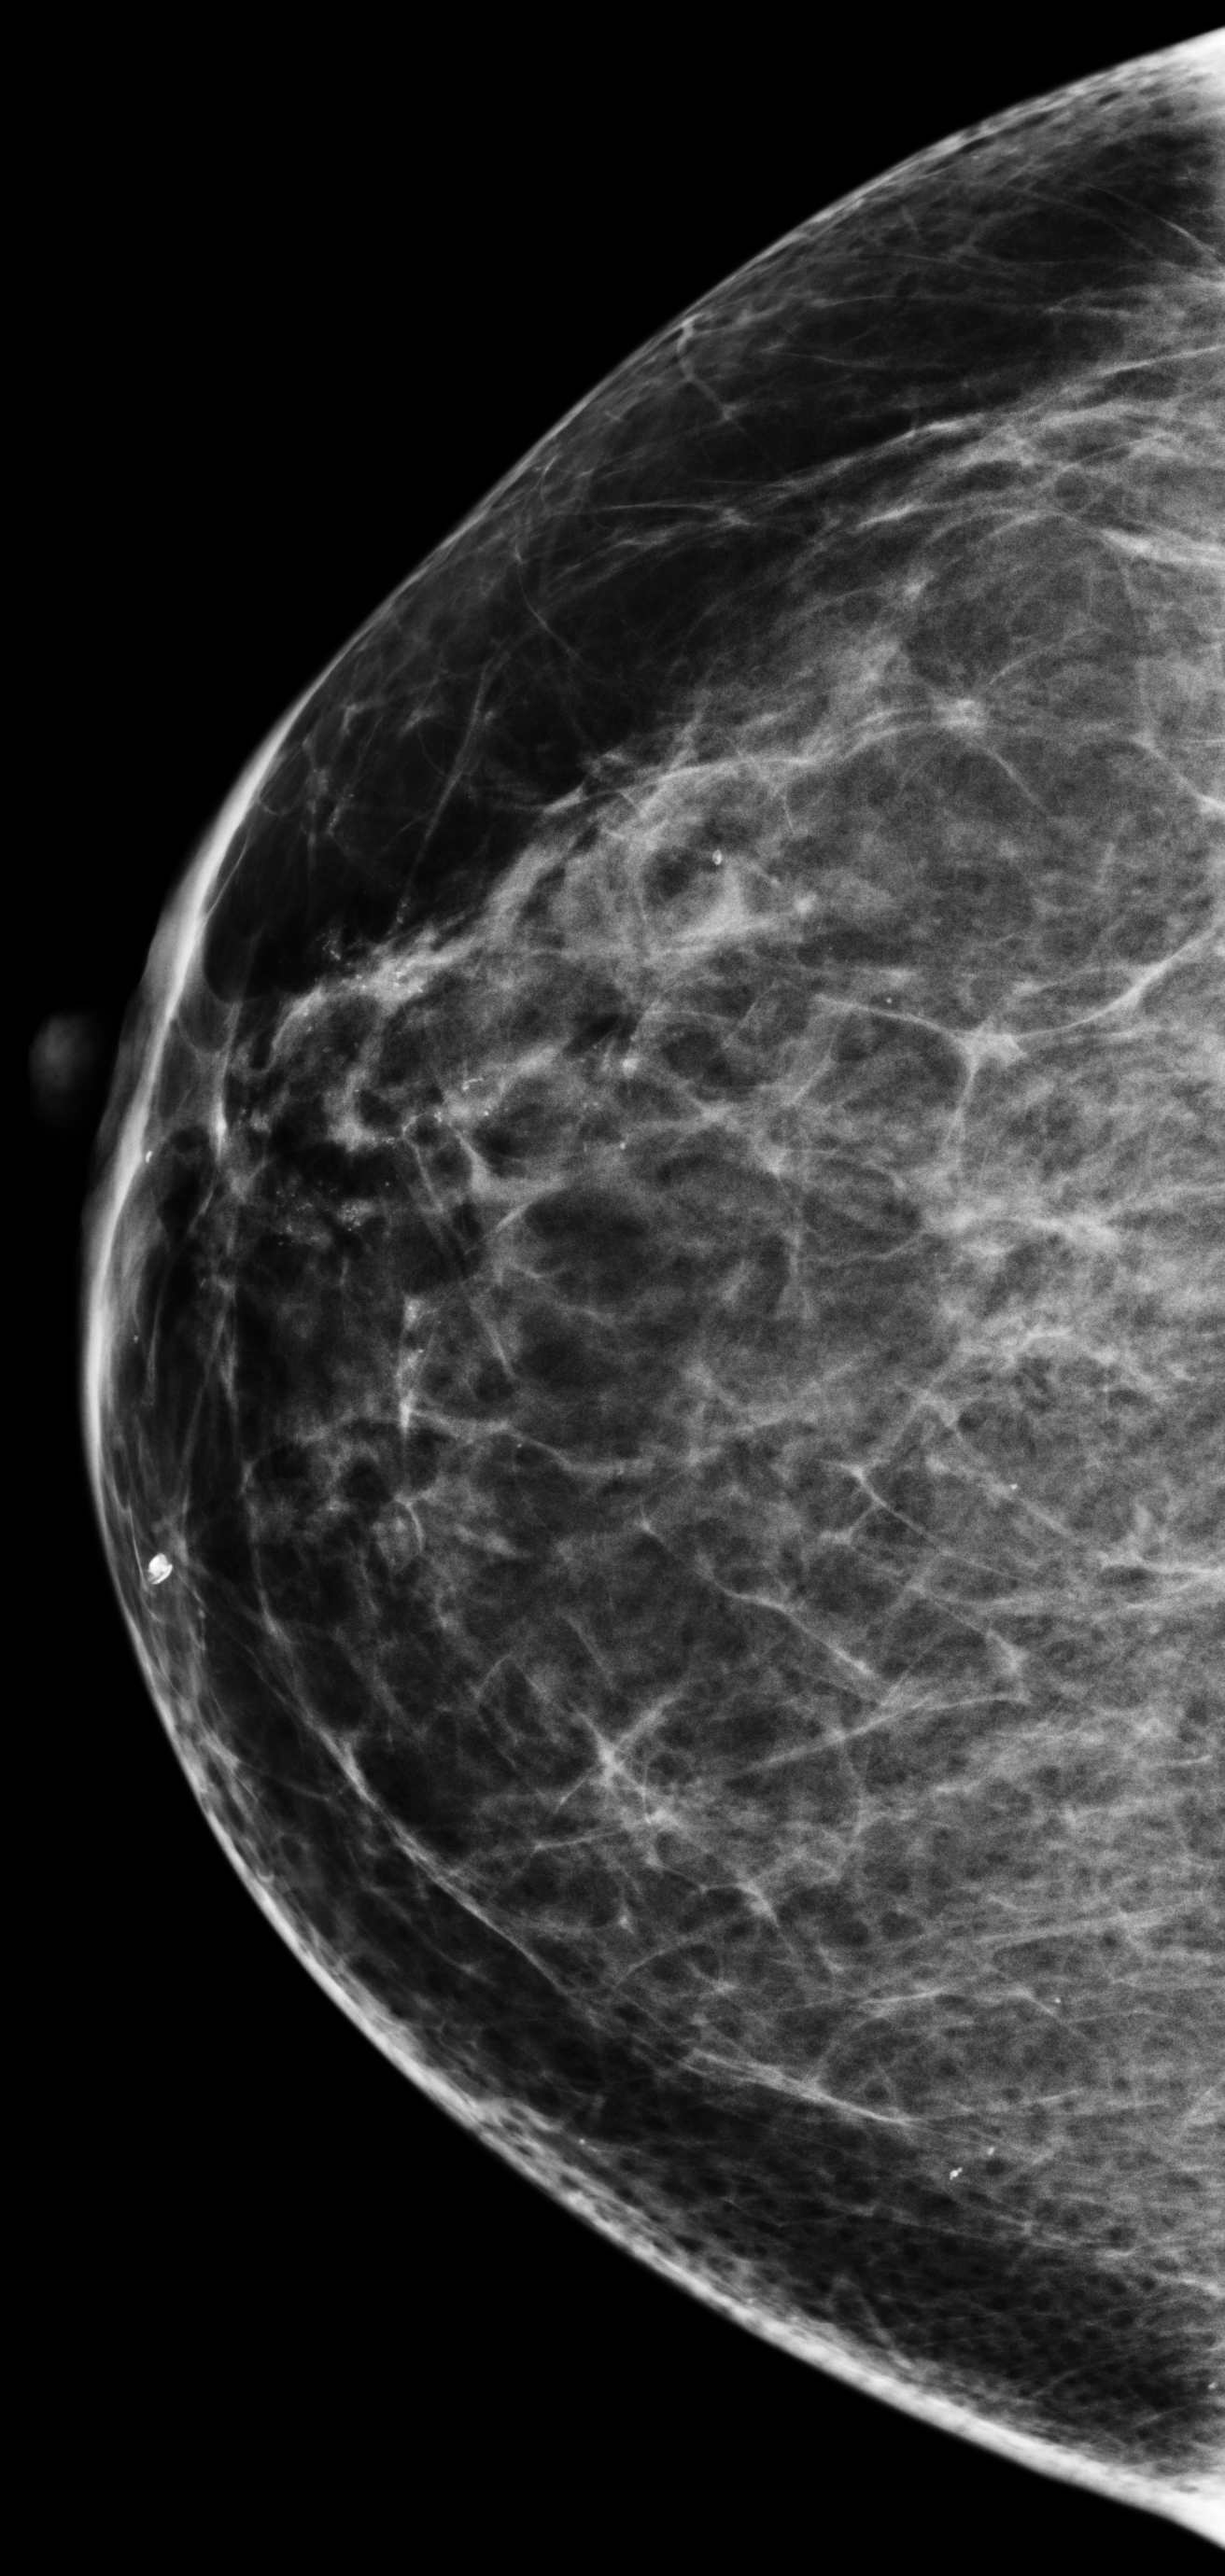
Examination: mammography. Right breast, craniocaudal (CC) view.
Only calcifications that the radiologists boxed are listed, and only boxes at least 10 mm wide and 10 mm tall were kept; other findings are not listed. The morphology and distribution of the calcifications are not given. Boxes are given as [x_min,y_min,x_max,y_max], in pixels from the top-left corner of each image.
{"image": 1, "finding": "calcifications", "boxes": [[179,903,719,1466]]}
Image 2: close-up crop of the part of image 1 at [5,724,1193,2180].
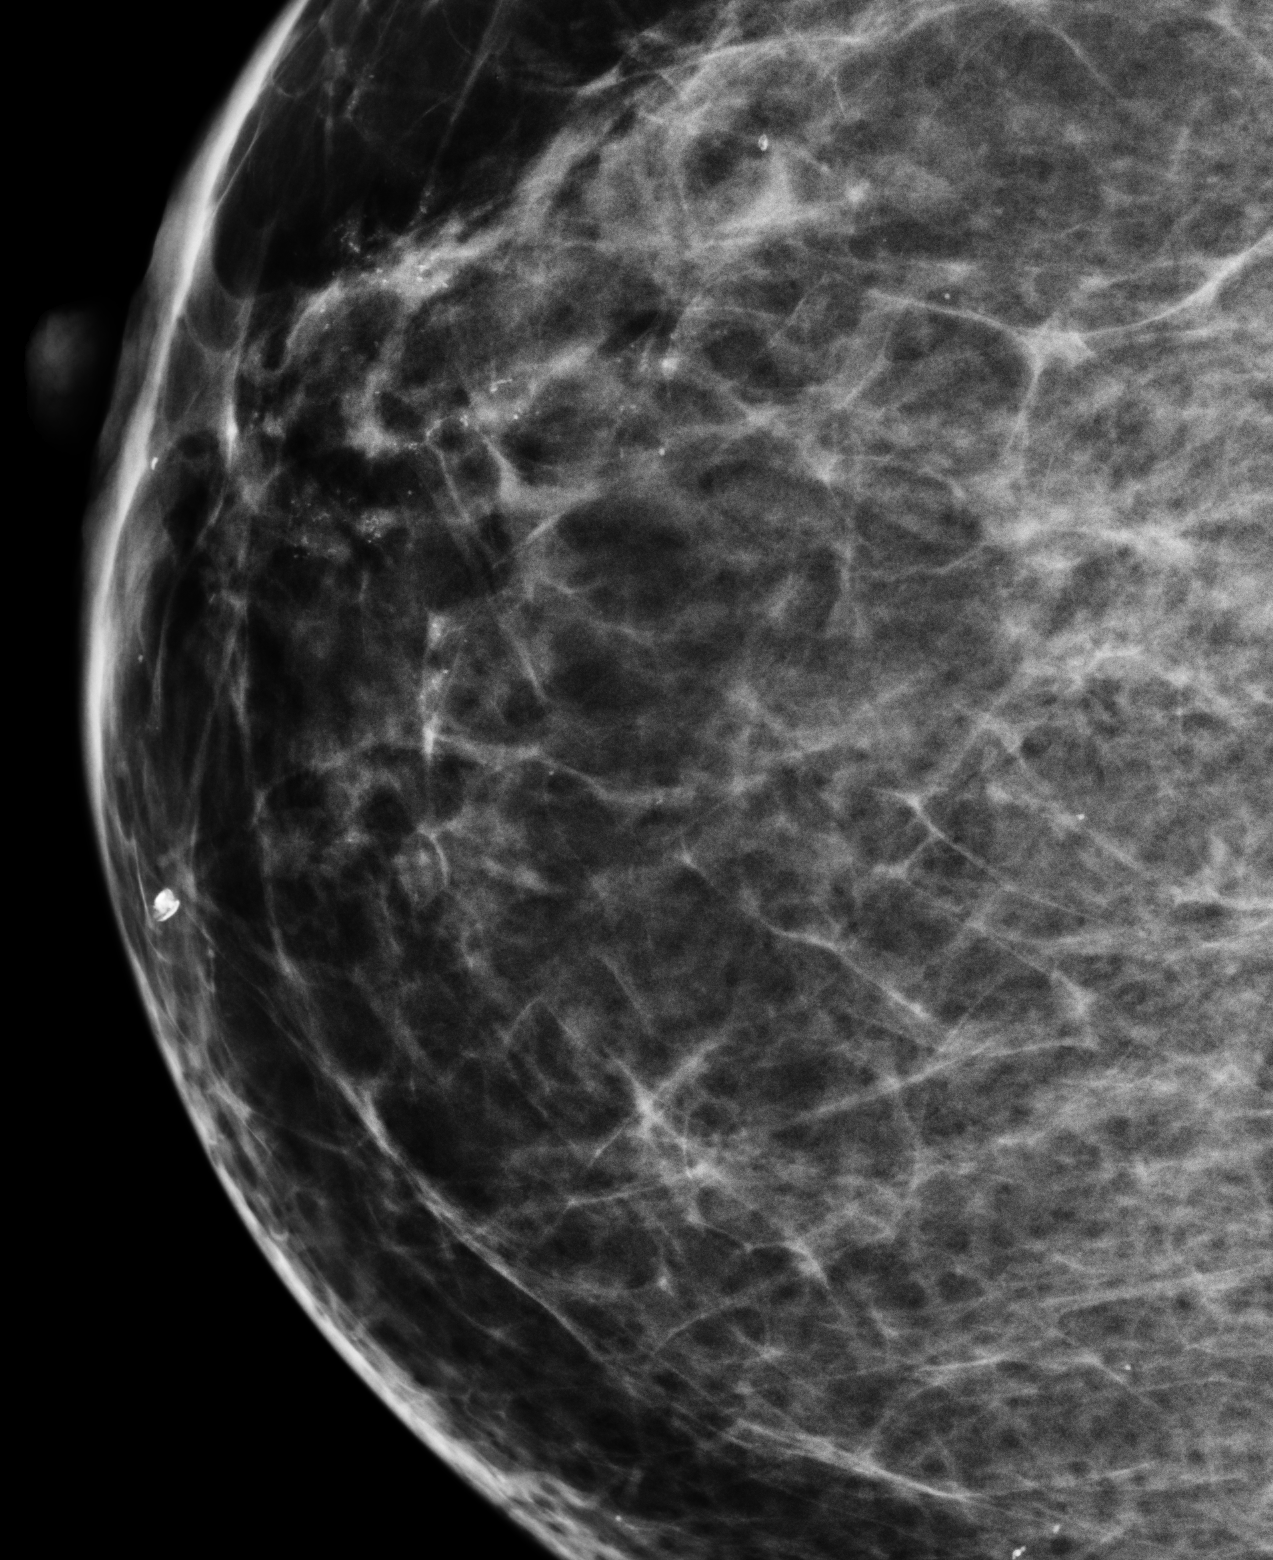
{"image": 2, "finding": "calcifications", "boxes": [[187,192,765,795]]}